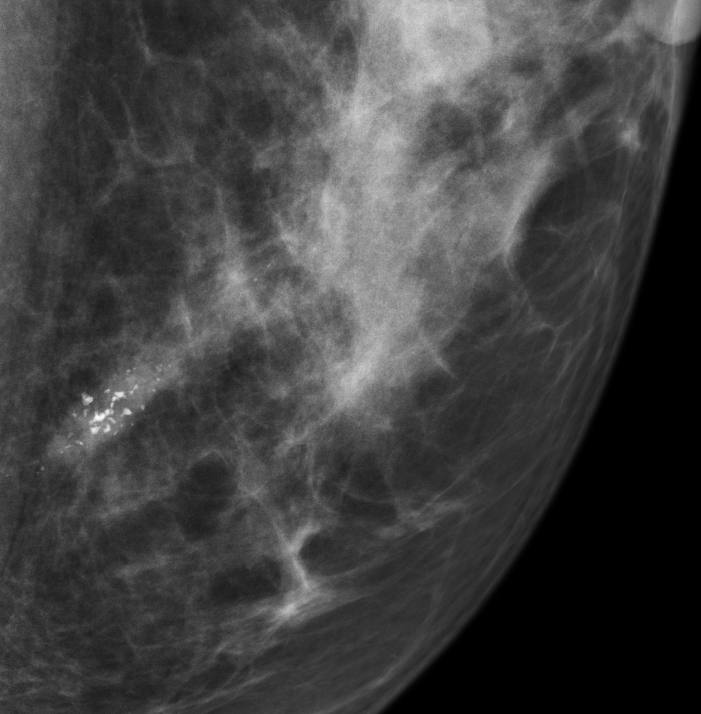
Cropped detail of a digital mammogram.
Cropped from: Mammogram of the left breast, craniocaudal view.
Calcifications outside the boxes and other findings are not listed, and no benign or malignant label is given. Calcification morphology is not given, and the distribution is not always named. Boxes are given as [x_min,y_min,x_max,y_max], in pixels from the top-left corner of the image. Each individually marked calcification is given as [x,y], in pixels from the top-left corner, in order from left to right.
{"finding": "microcalcifications", "boxes": [[6,332,202,500]], "calcification_count": 27, "calcifications": [[38,473], [42,468], [61,451], [74,414], [81,443], [85,412], [88,399], [94,429], [97,417], [107,390], [107,411], [107,429], [112,404], [113,421], [114,398], [120,394], [128,370], [128,412], [131,392], [132,424], [135,368], [135,387], [142,407], [153,390], [158,379], [159,369], [169,365]]}